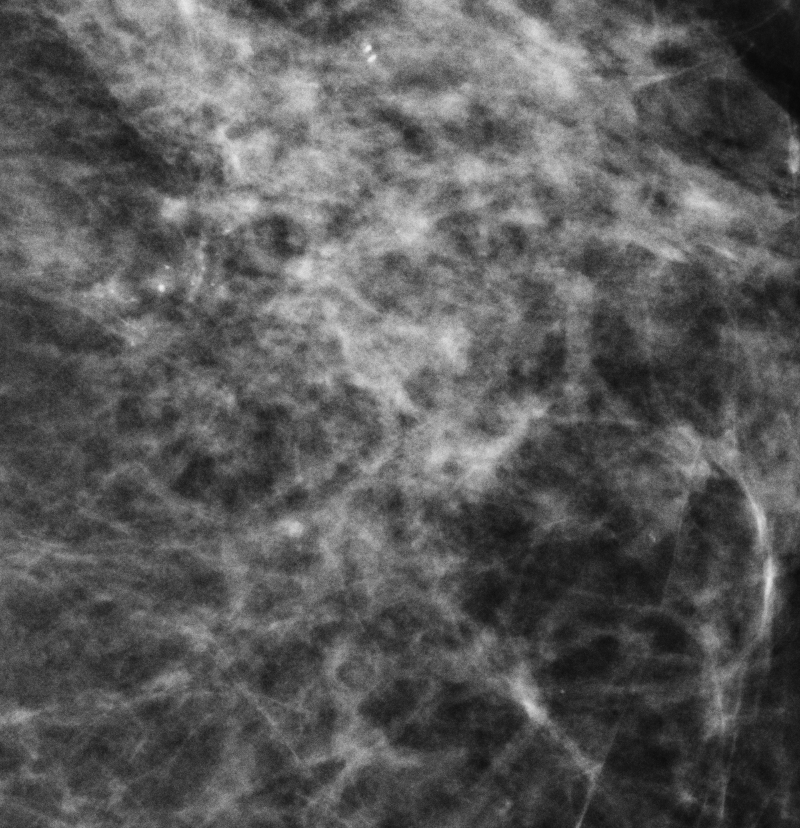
This image is cropped from a mammogram.
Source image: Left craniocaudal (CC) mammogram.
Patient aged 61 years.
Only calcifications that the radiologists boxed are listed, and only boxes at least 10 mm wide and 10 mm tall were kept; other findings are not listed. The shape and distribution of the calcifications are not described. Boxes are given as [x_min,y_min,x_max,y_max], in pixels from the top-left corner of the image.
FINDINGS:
Marked: microcalcifications, at [52,181,273,345].